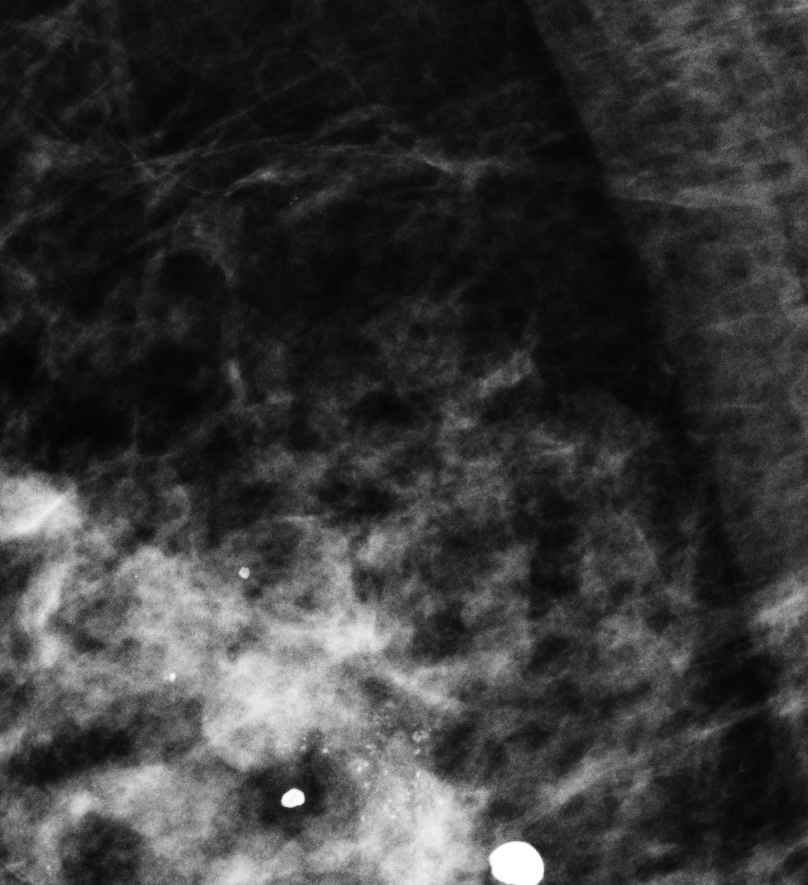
Cropped detail of a digital mammogram.
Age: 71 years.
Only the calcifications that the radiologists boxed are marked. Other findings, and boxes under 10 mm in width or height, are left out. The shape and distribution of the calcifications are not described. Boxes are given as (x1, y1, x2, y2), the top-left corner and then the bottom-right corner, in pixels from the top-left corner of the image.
Microcalcifications are marked (one box): (300, 685, 474, 845).